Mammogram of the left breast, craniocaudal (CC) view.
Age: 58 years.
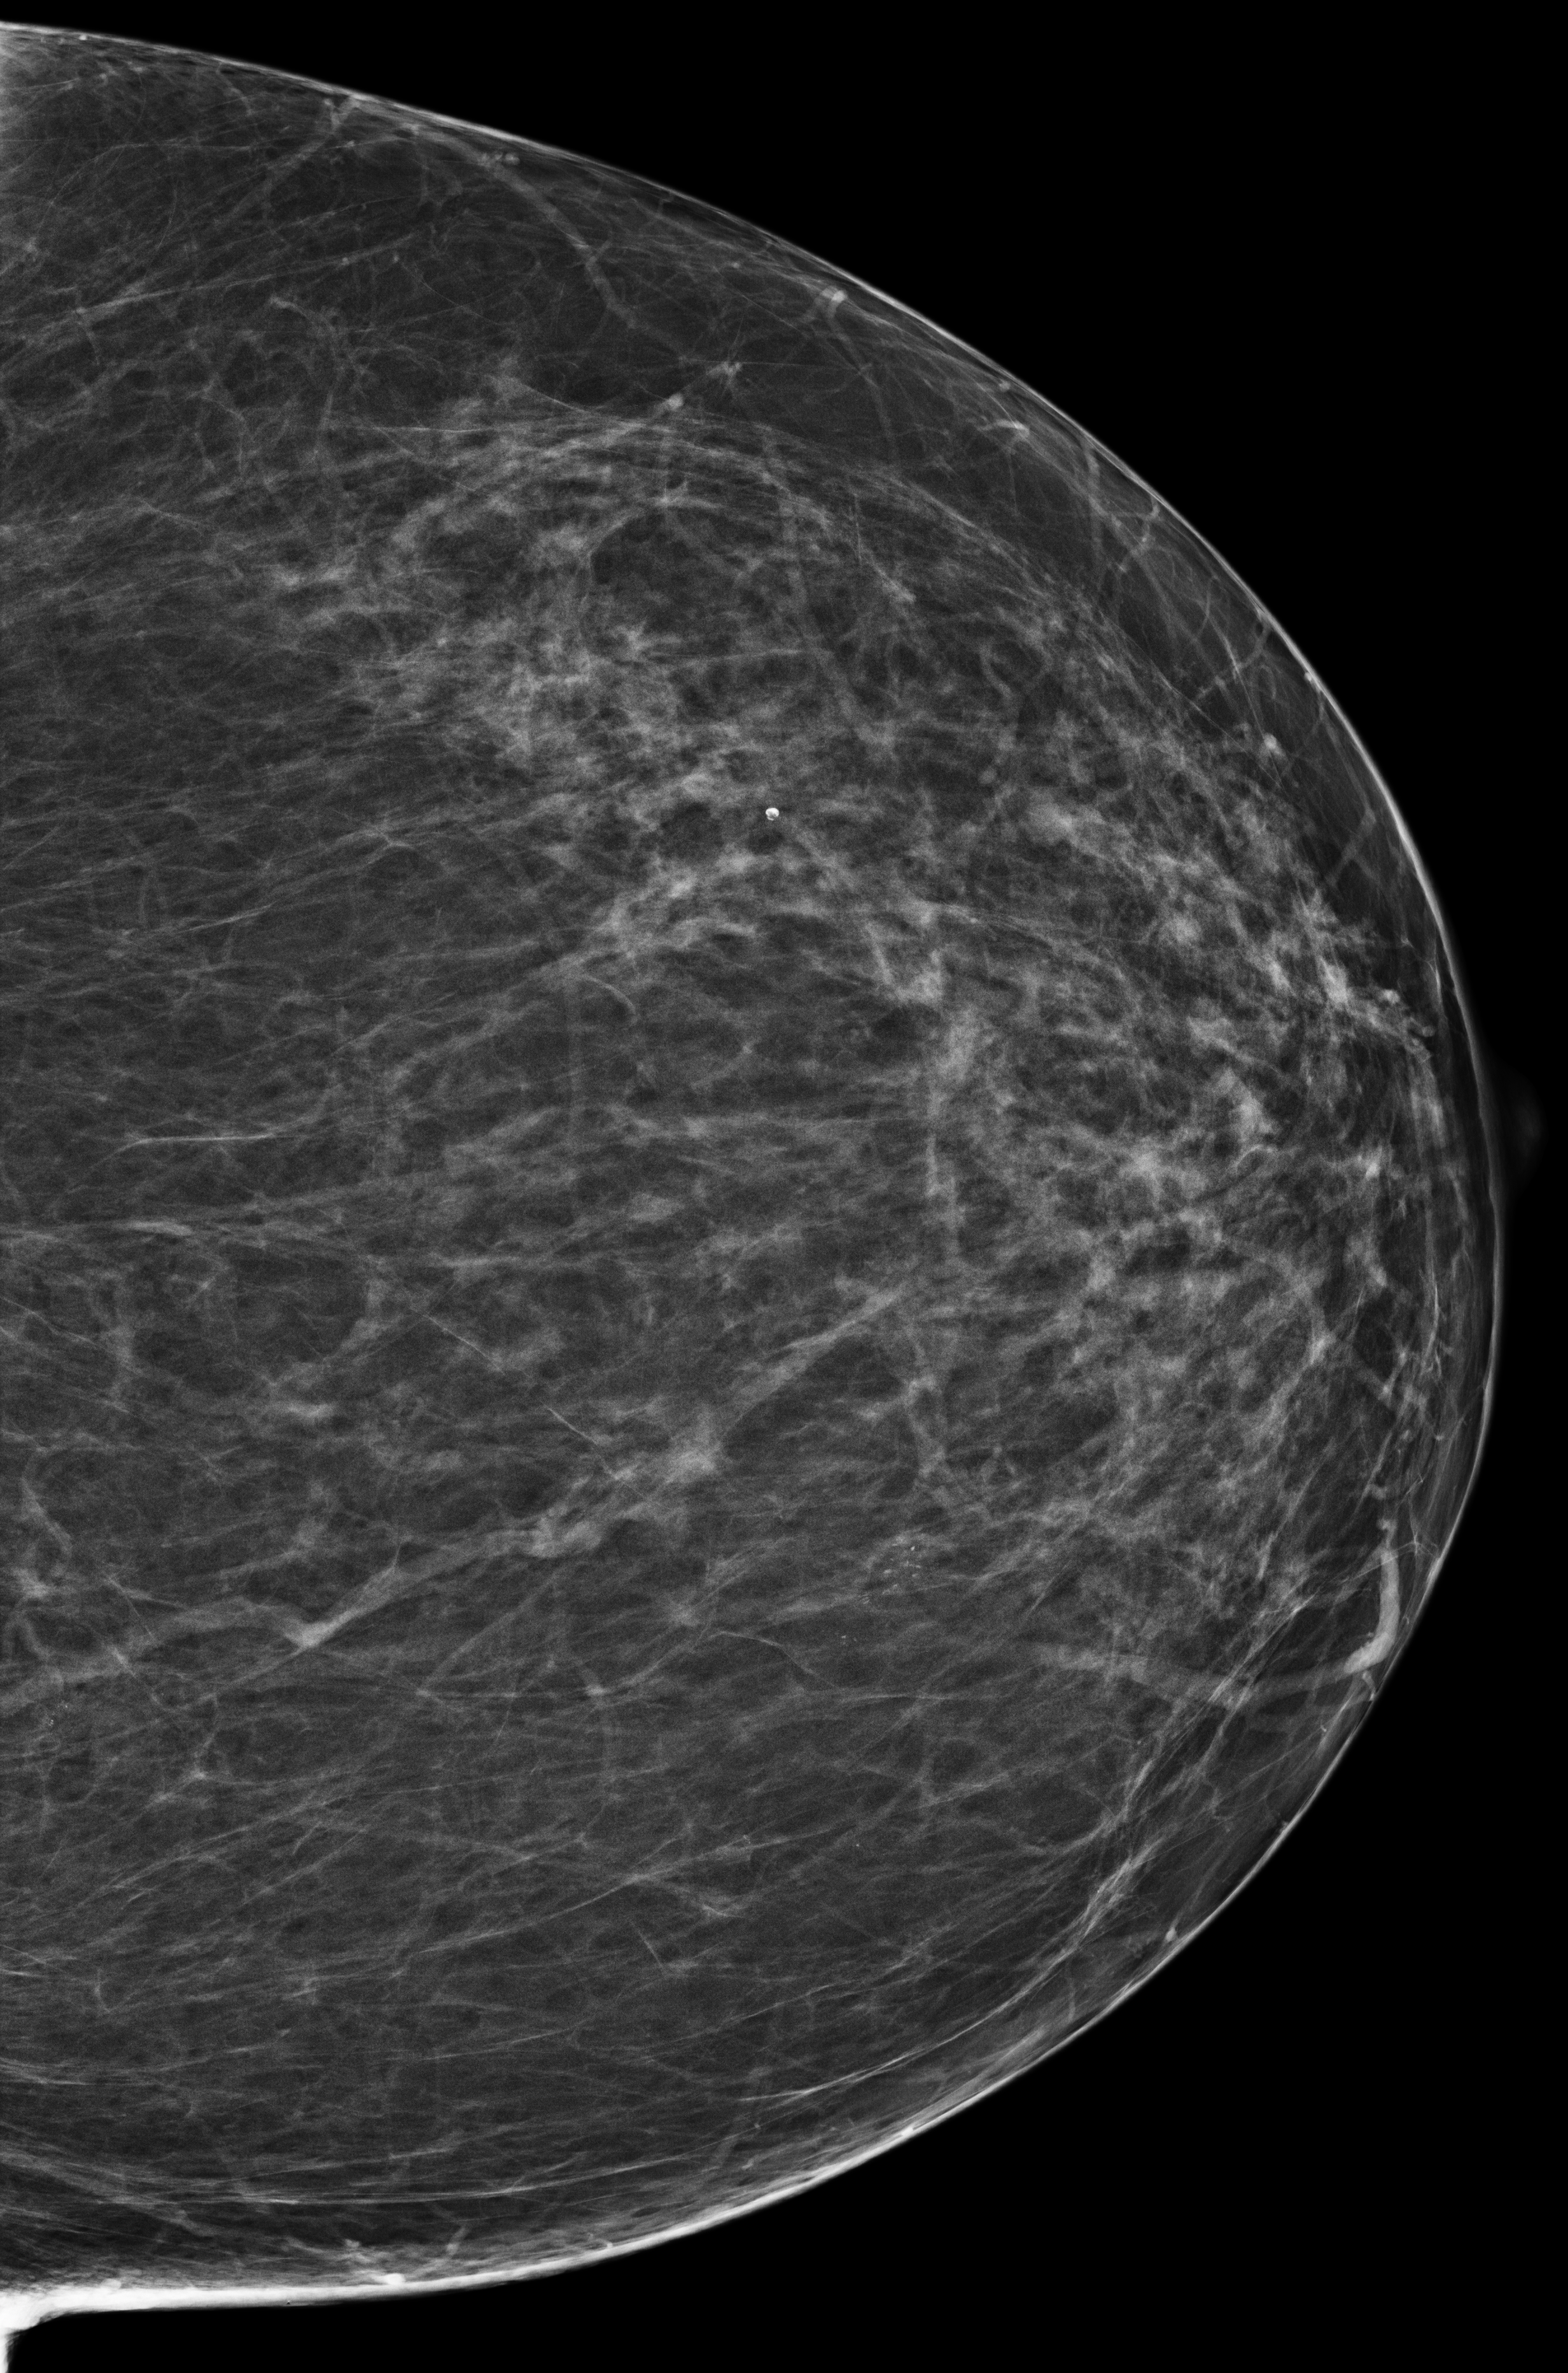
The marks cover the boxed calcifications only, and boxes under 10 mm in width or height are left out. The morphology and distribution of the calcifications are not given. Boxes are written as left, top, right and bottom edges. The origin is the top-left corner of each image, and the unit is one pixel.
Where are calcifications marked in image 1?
Calcifications are marked in image 1 (one box): {"left": 846, "top": 1507, "right": 951, "bottom": 1625}.
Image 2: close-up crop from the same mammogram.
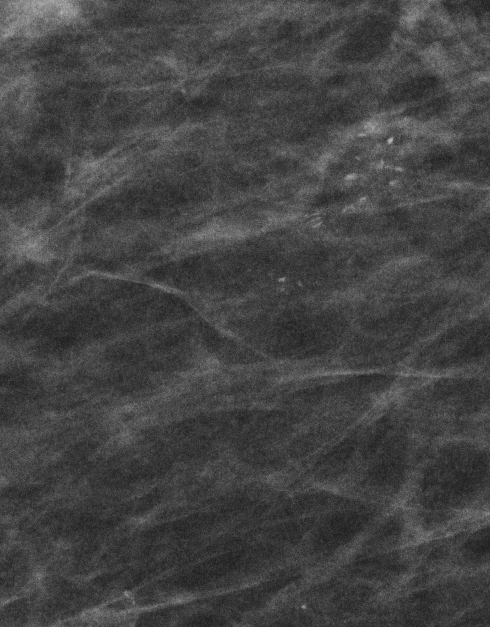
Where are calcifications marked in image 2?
The marked calcifications lie within {"left": 286, "top": 75, "right": 451, "bottom": 261} in image 2.